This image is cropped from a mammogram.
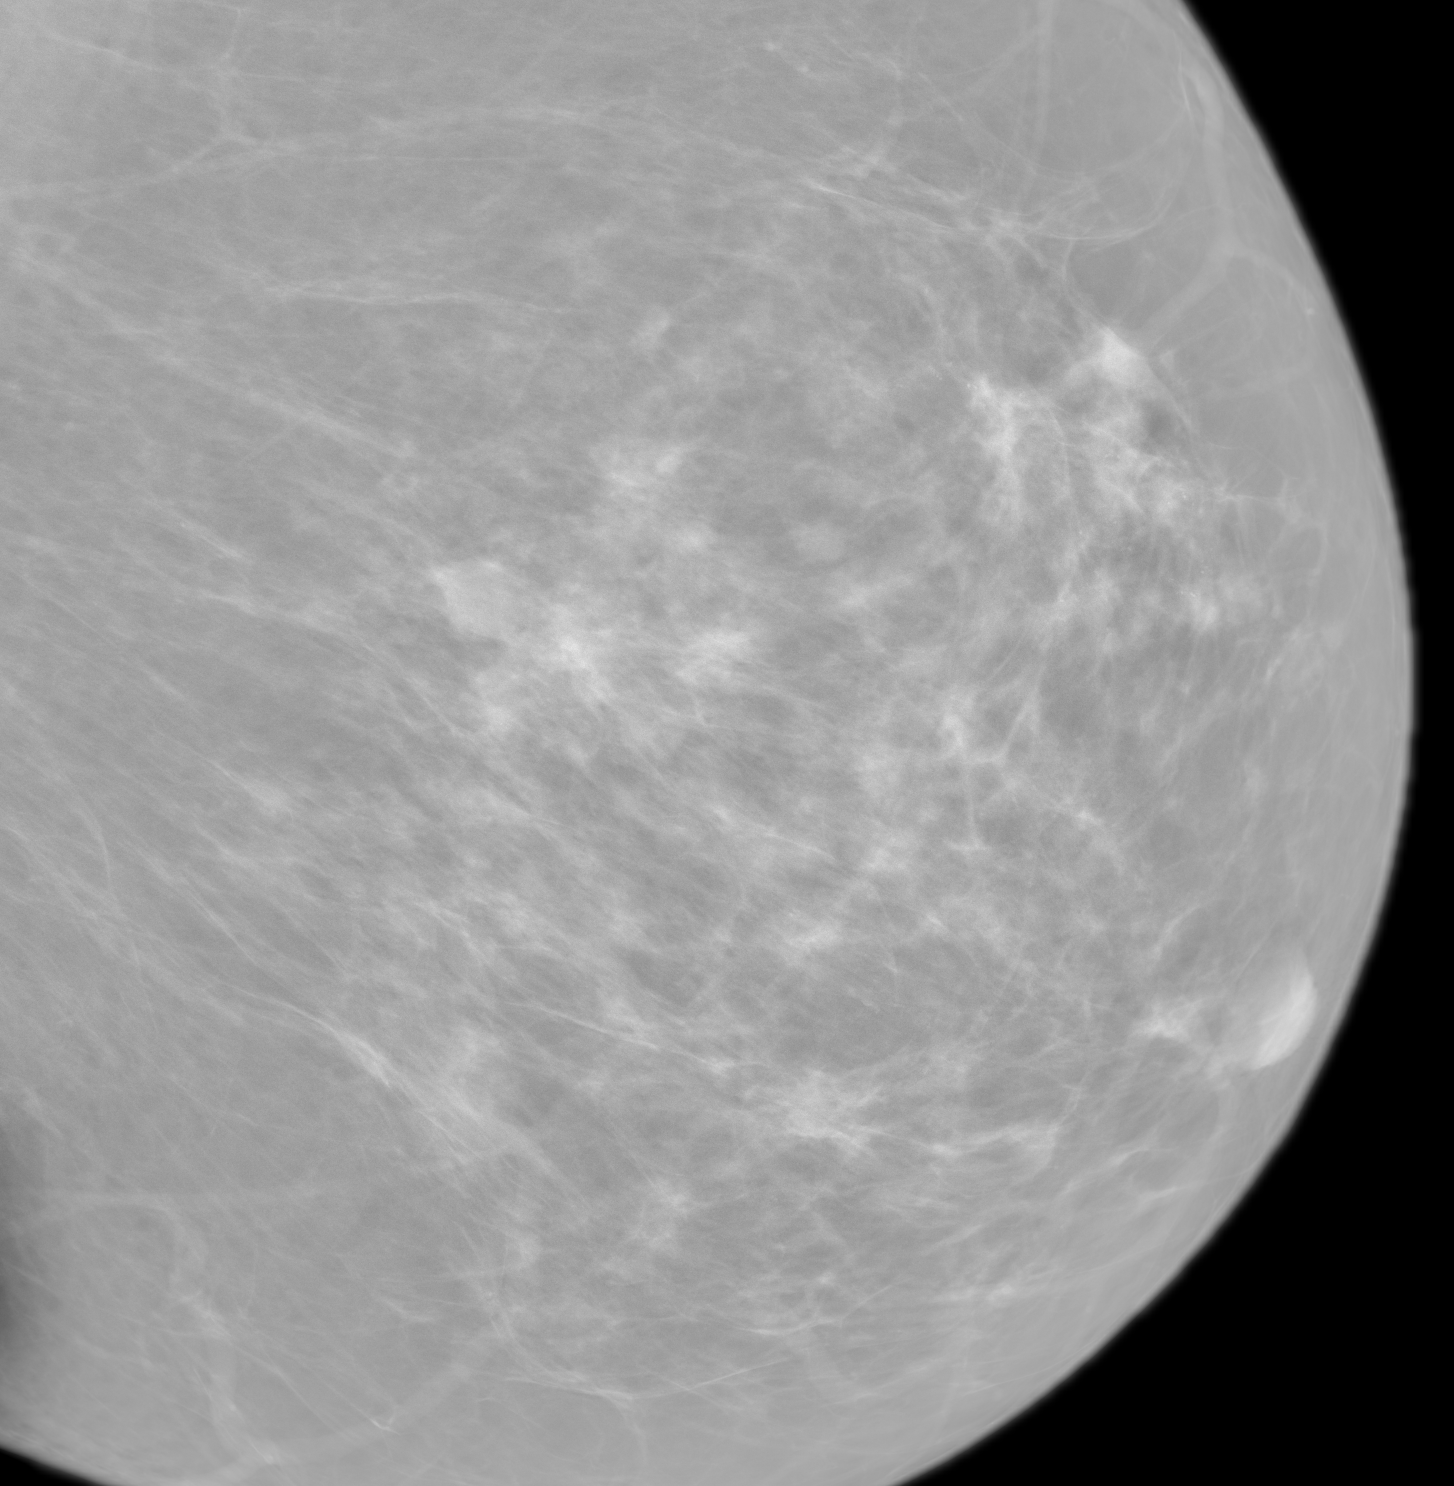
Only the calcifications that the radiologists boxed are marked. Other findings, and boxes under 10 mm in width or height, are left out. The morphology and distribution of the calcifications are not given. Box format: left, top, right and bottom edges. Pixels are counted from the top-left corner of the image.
The radiologists marked calcifications: (left=866, top=349, right=1276, bottom=664).